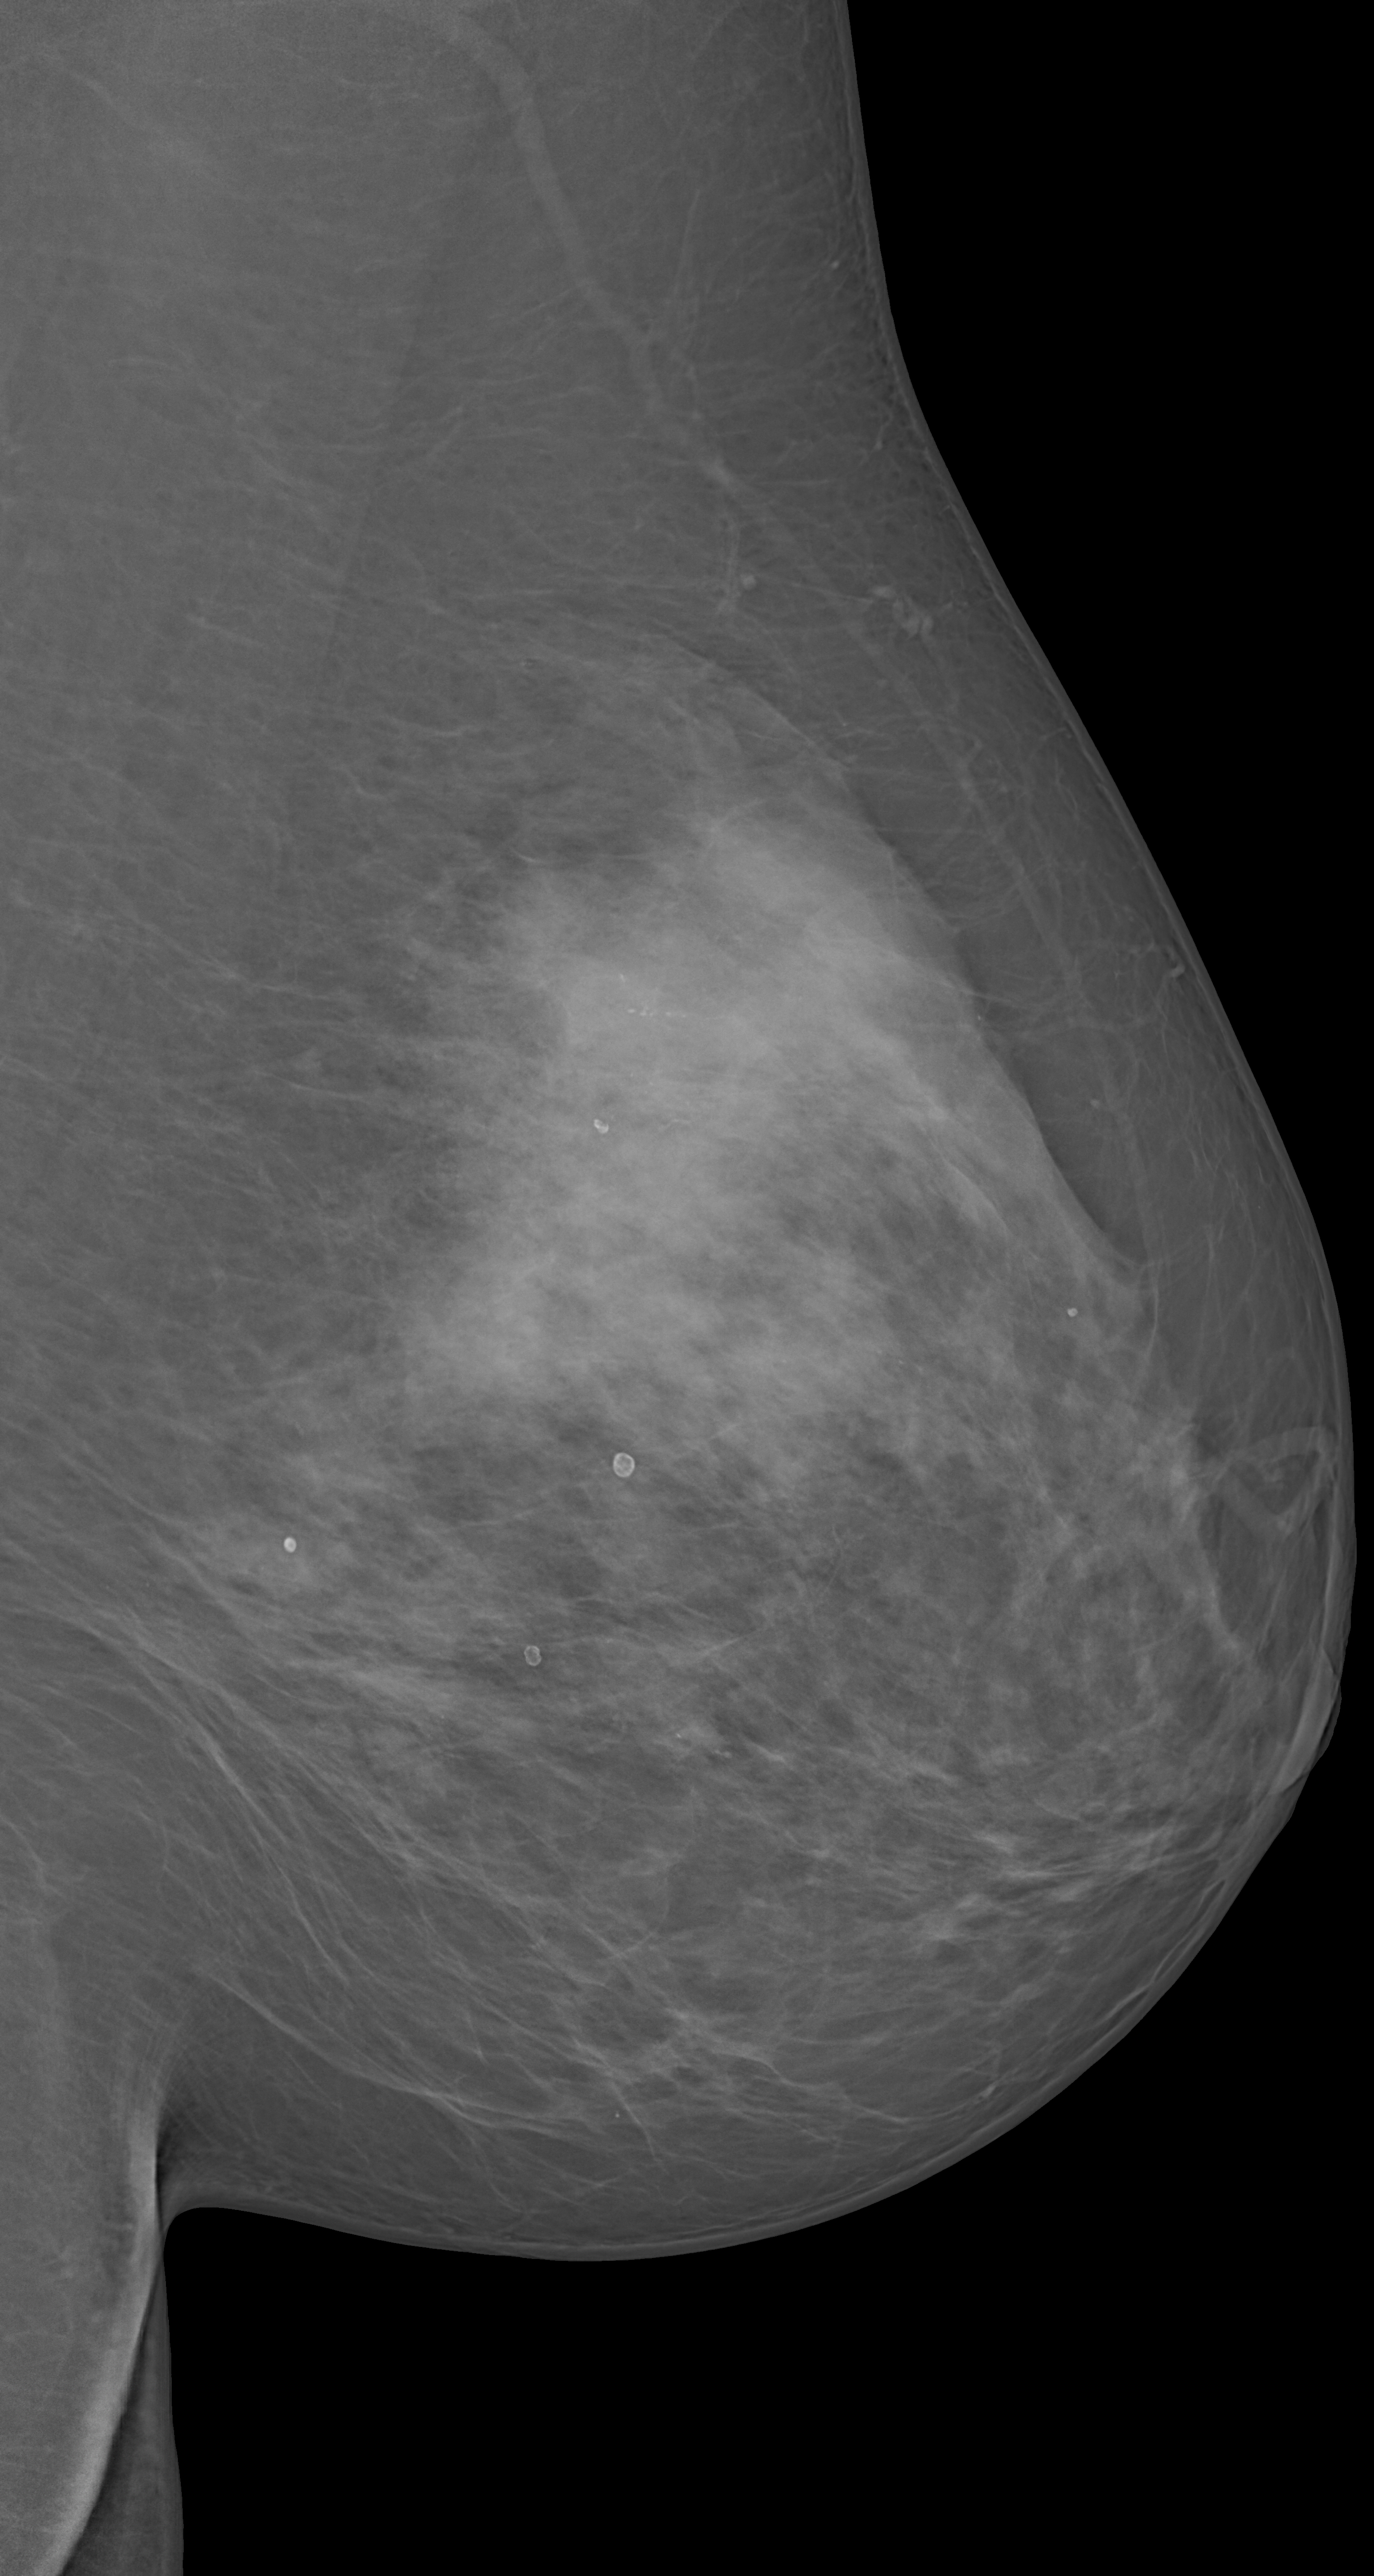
This is the MLO view of the left breast.
Acquired on a Philips unit.
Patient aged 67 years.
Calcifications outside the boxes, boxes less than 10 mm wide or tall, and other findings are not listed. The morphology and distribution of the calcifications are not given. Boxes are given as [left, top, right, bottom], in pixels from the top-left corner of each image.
Marked calcifications in image 1: [595, 967, 719, 1088]
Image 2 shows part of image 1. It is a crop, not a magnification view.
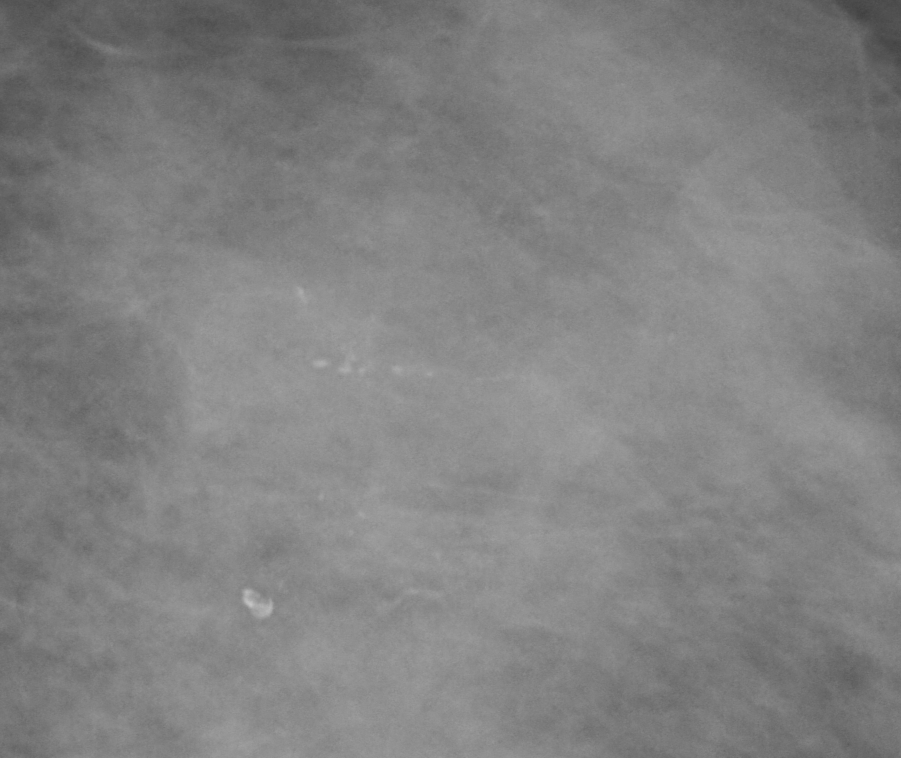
Marked calcifications in image 2: [244, 273, 503, 523]